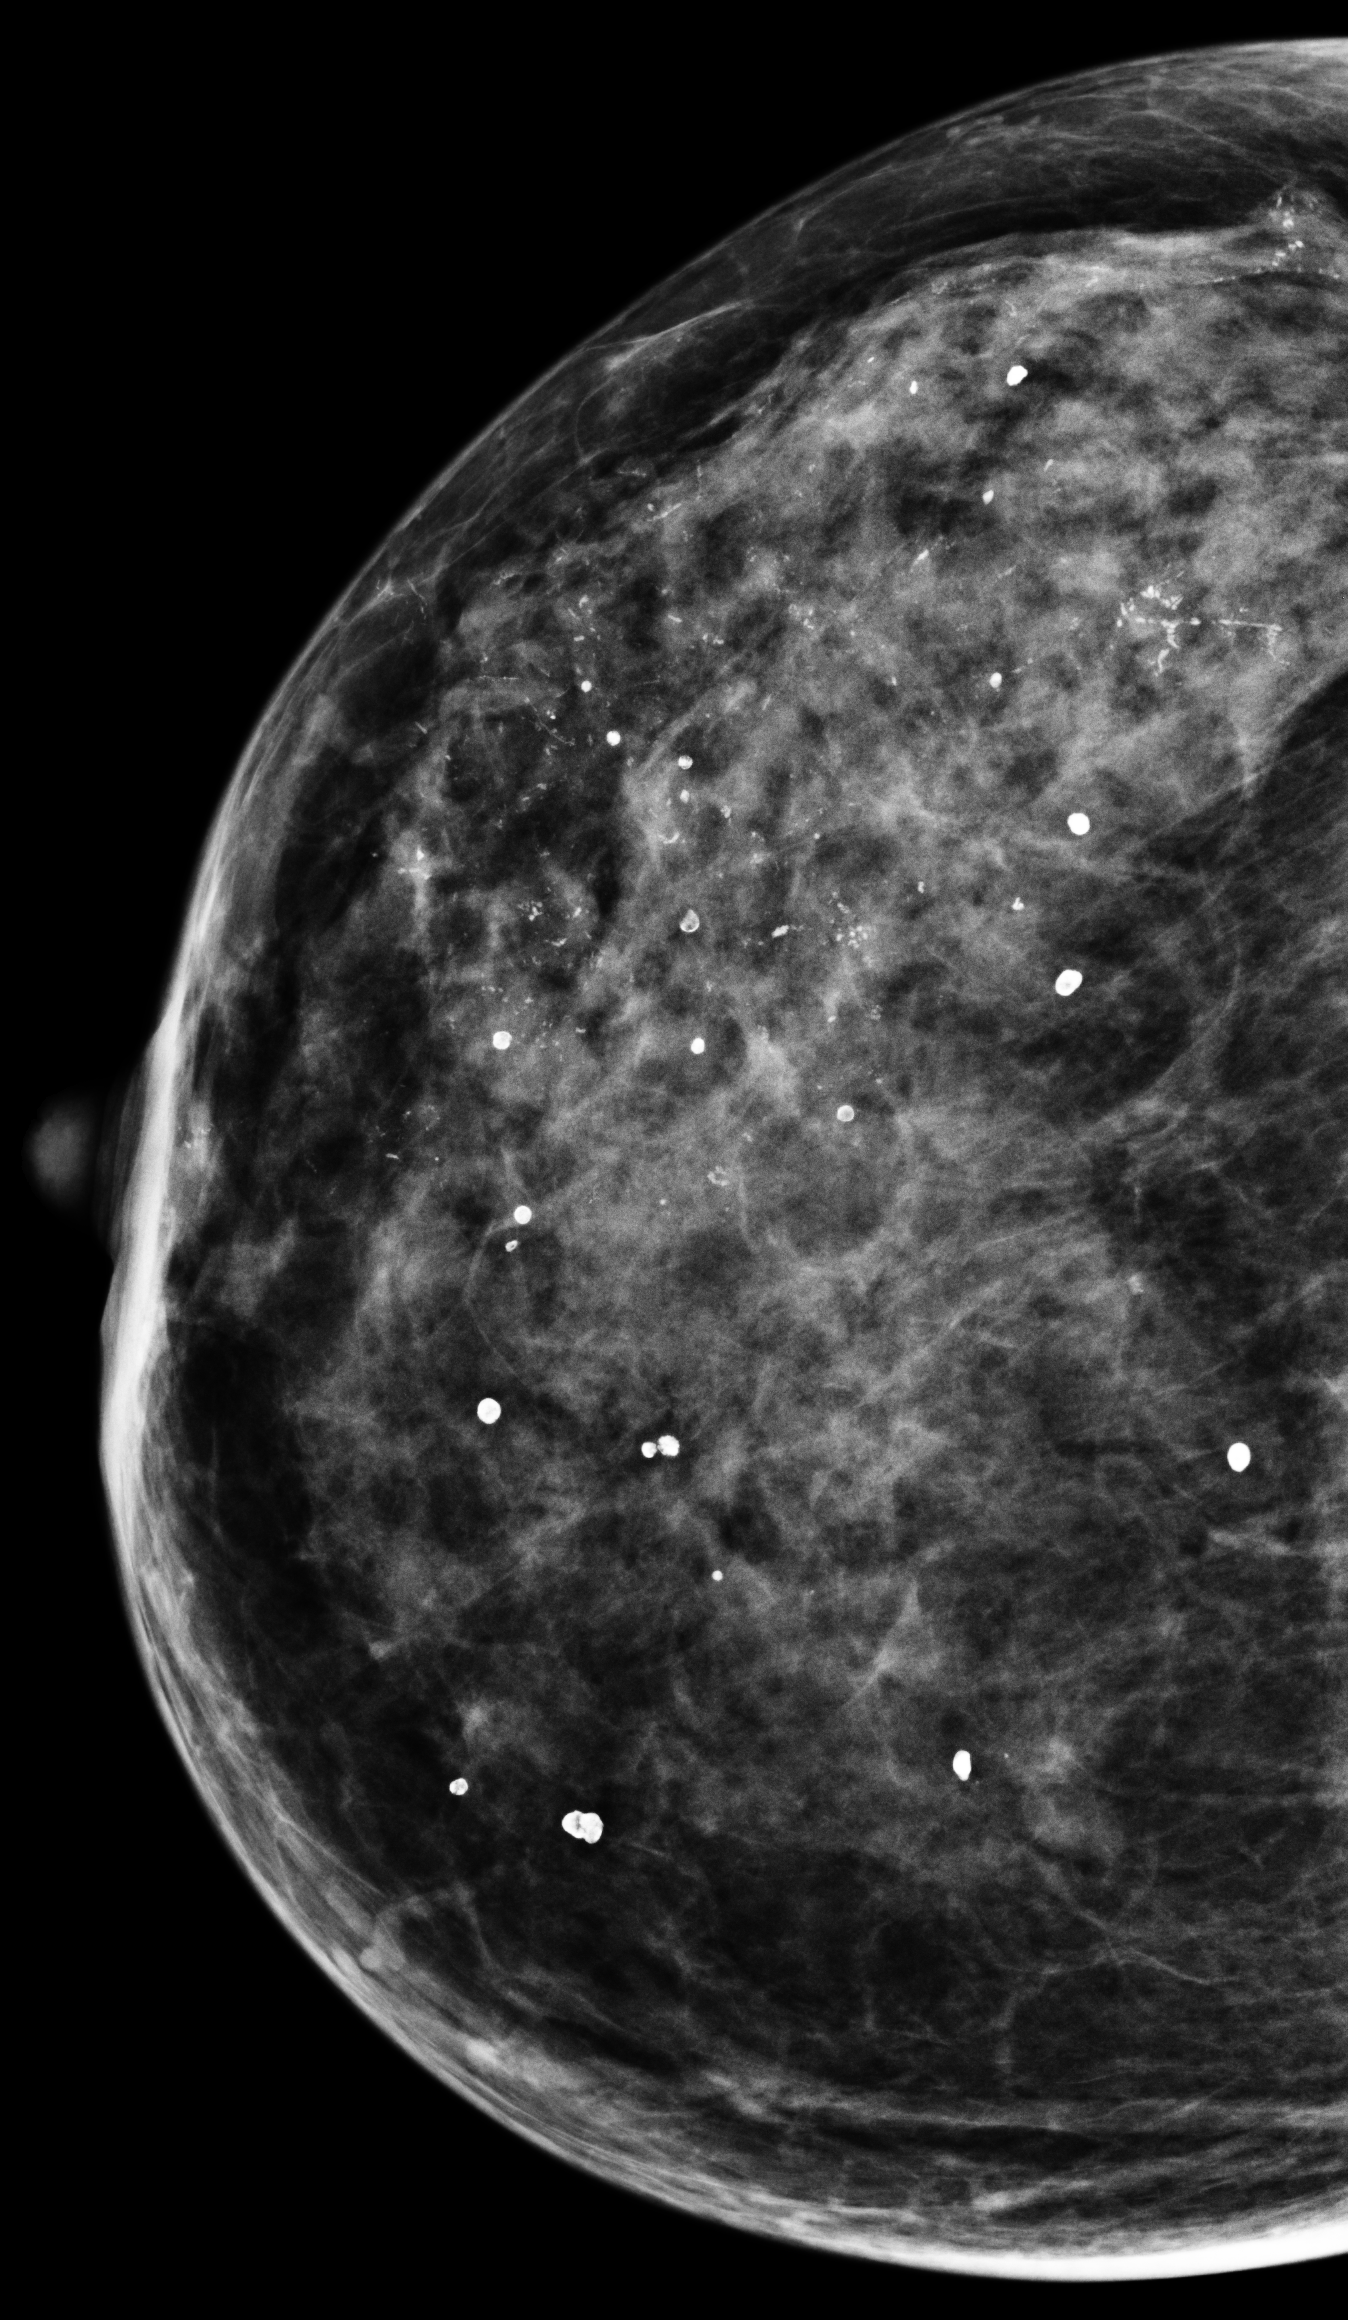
Examination: mammography. Right breast, craniocaudal (CC) view.
Acquired on a Hologic unit.
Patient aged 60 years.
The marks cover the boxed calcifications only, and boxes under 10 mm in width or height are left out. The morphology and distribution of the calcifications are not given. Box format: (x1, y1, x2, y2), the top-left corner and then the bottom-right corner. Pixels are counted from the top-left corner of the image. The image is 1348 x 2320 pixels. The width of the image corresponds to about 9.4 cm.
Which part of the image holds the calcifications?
Marked: calcifications, at (136, 158, 1348, 1265).
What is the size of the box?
Size of the box: about 85 x 77 mm (width x height).